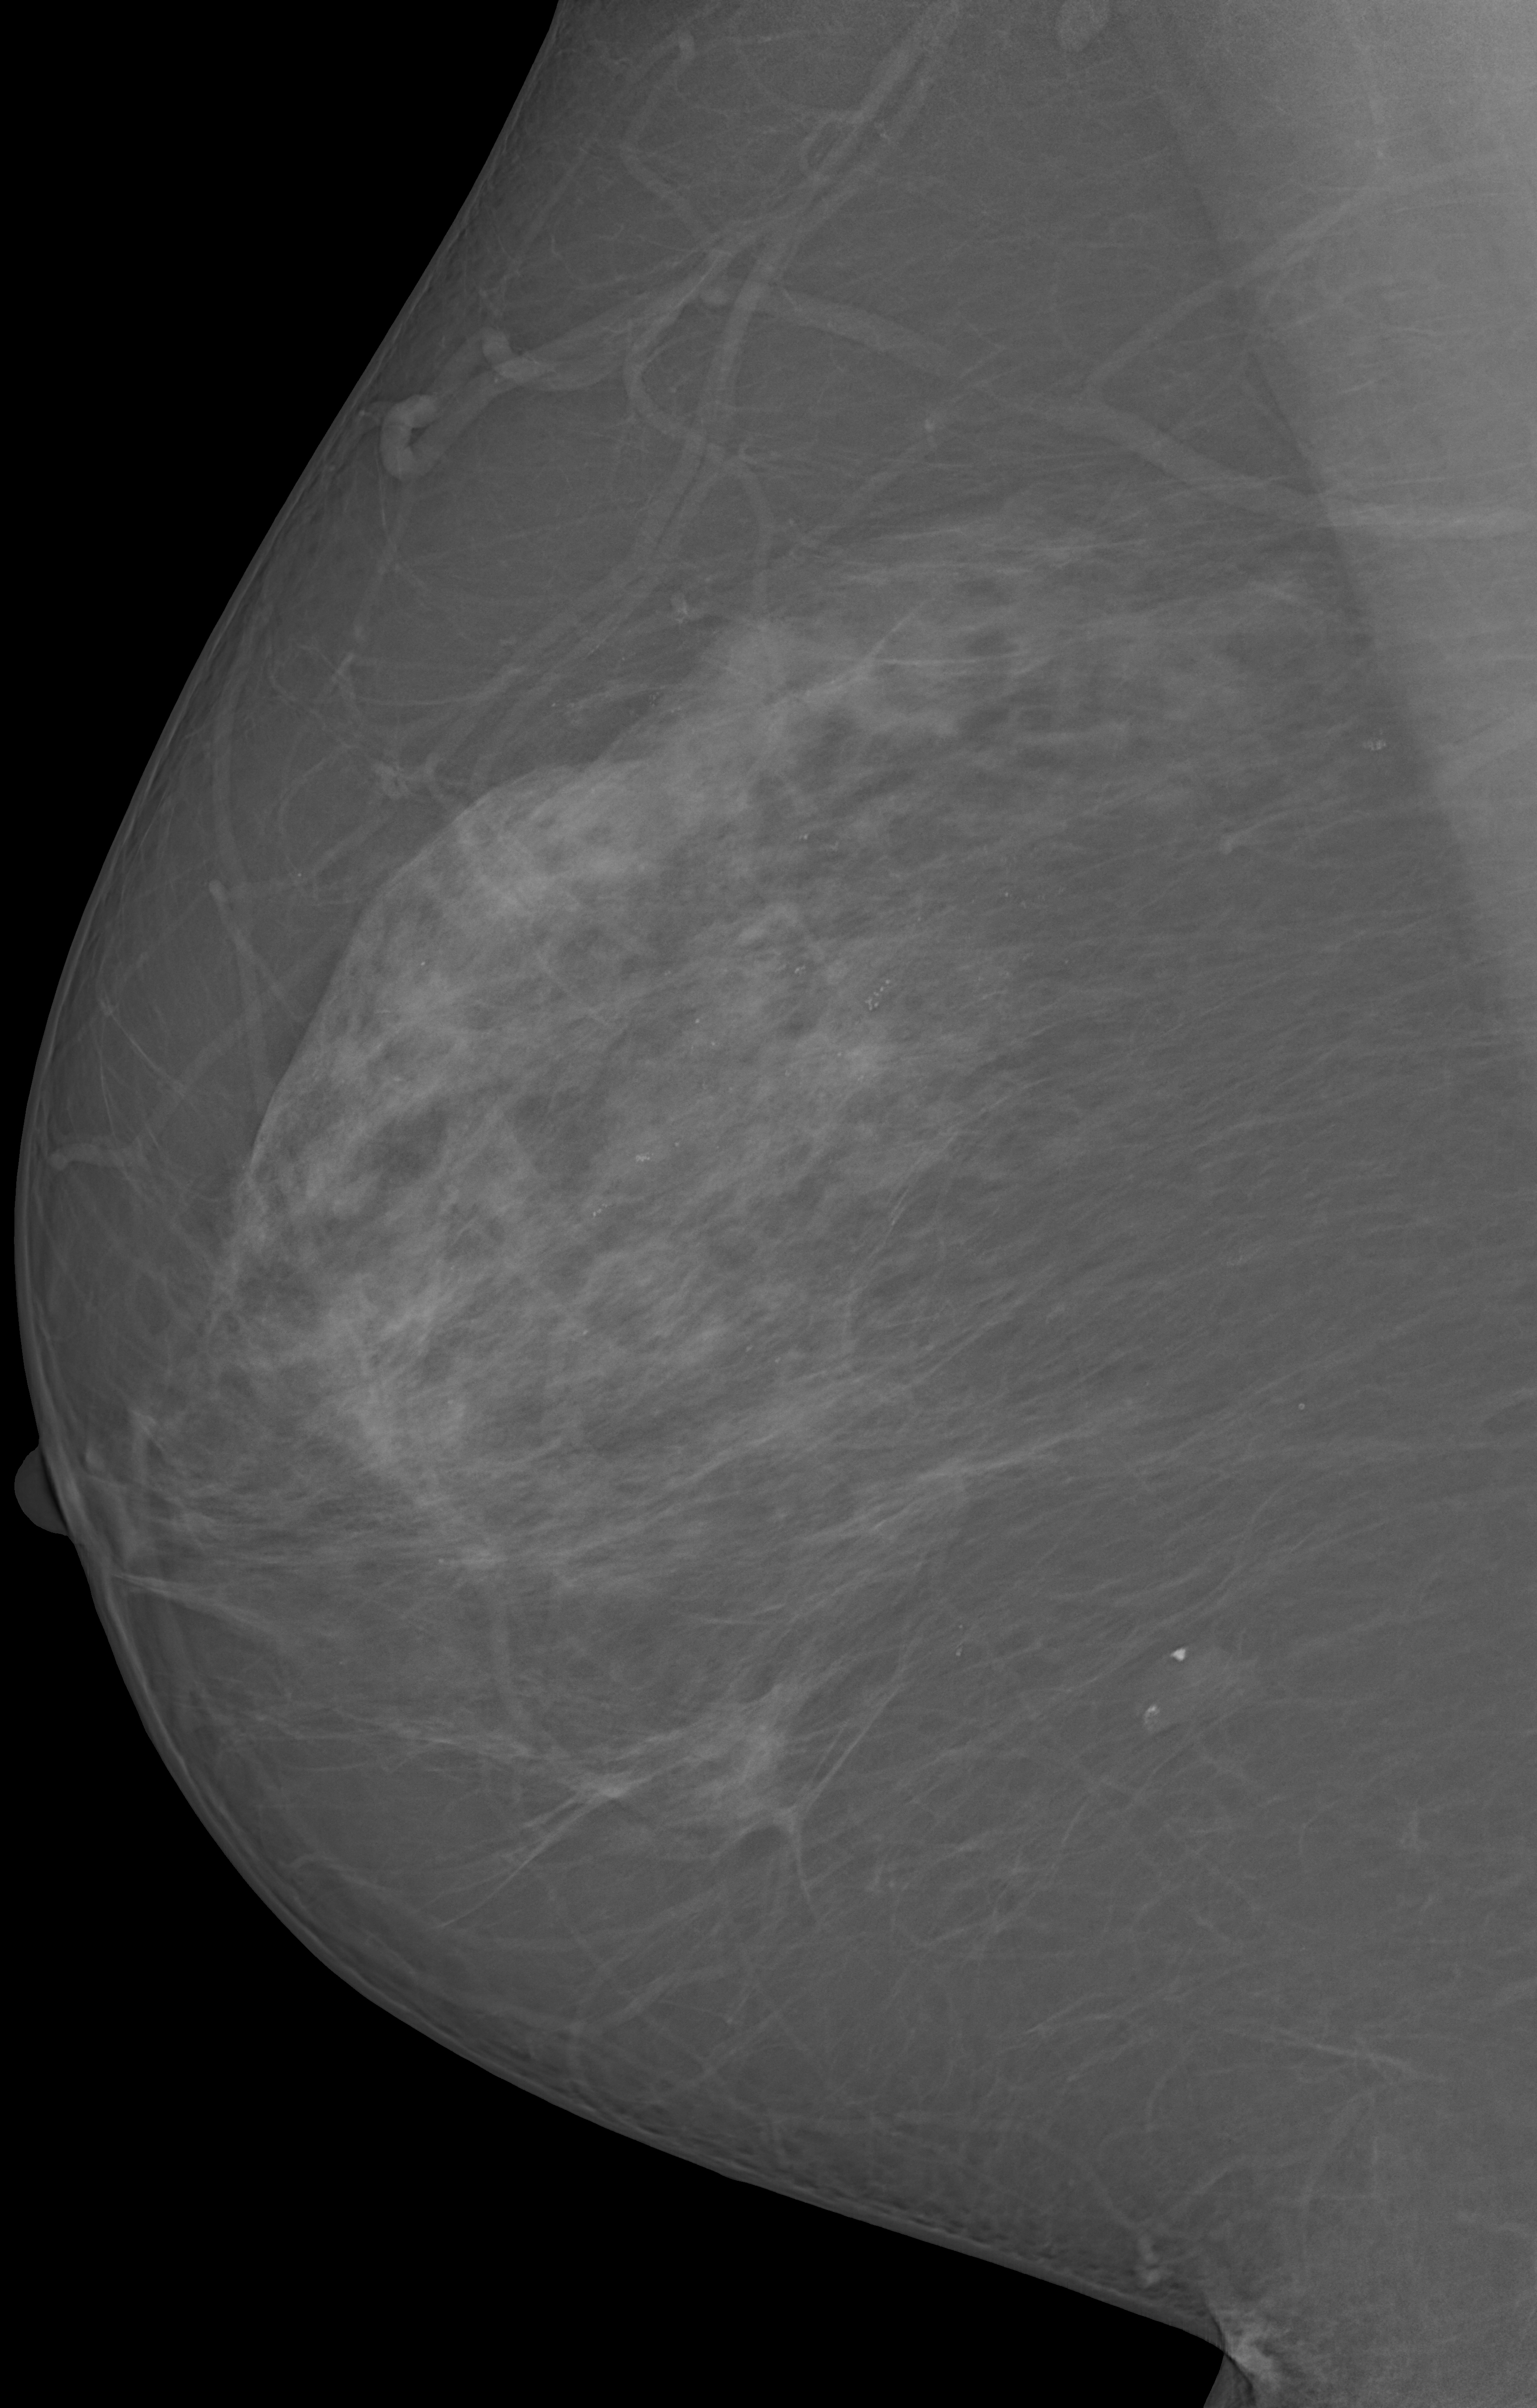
MLO view, right breast, digital mammogram.
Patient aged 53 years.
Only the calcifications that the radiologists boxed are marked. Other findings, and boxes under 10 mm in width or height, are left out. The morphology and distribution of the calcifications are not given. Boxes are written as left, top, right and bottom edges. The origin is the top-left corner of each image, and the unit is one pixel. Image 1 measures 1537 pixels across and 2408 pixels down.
Marked in image 1: microcalcifications, at {"left": 550, "top": 892, "right": 1004, "bottom": 1267}.
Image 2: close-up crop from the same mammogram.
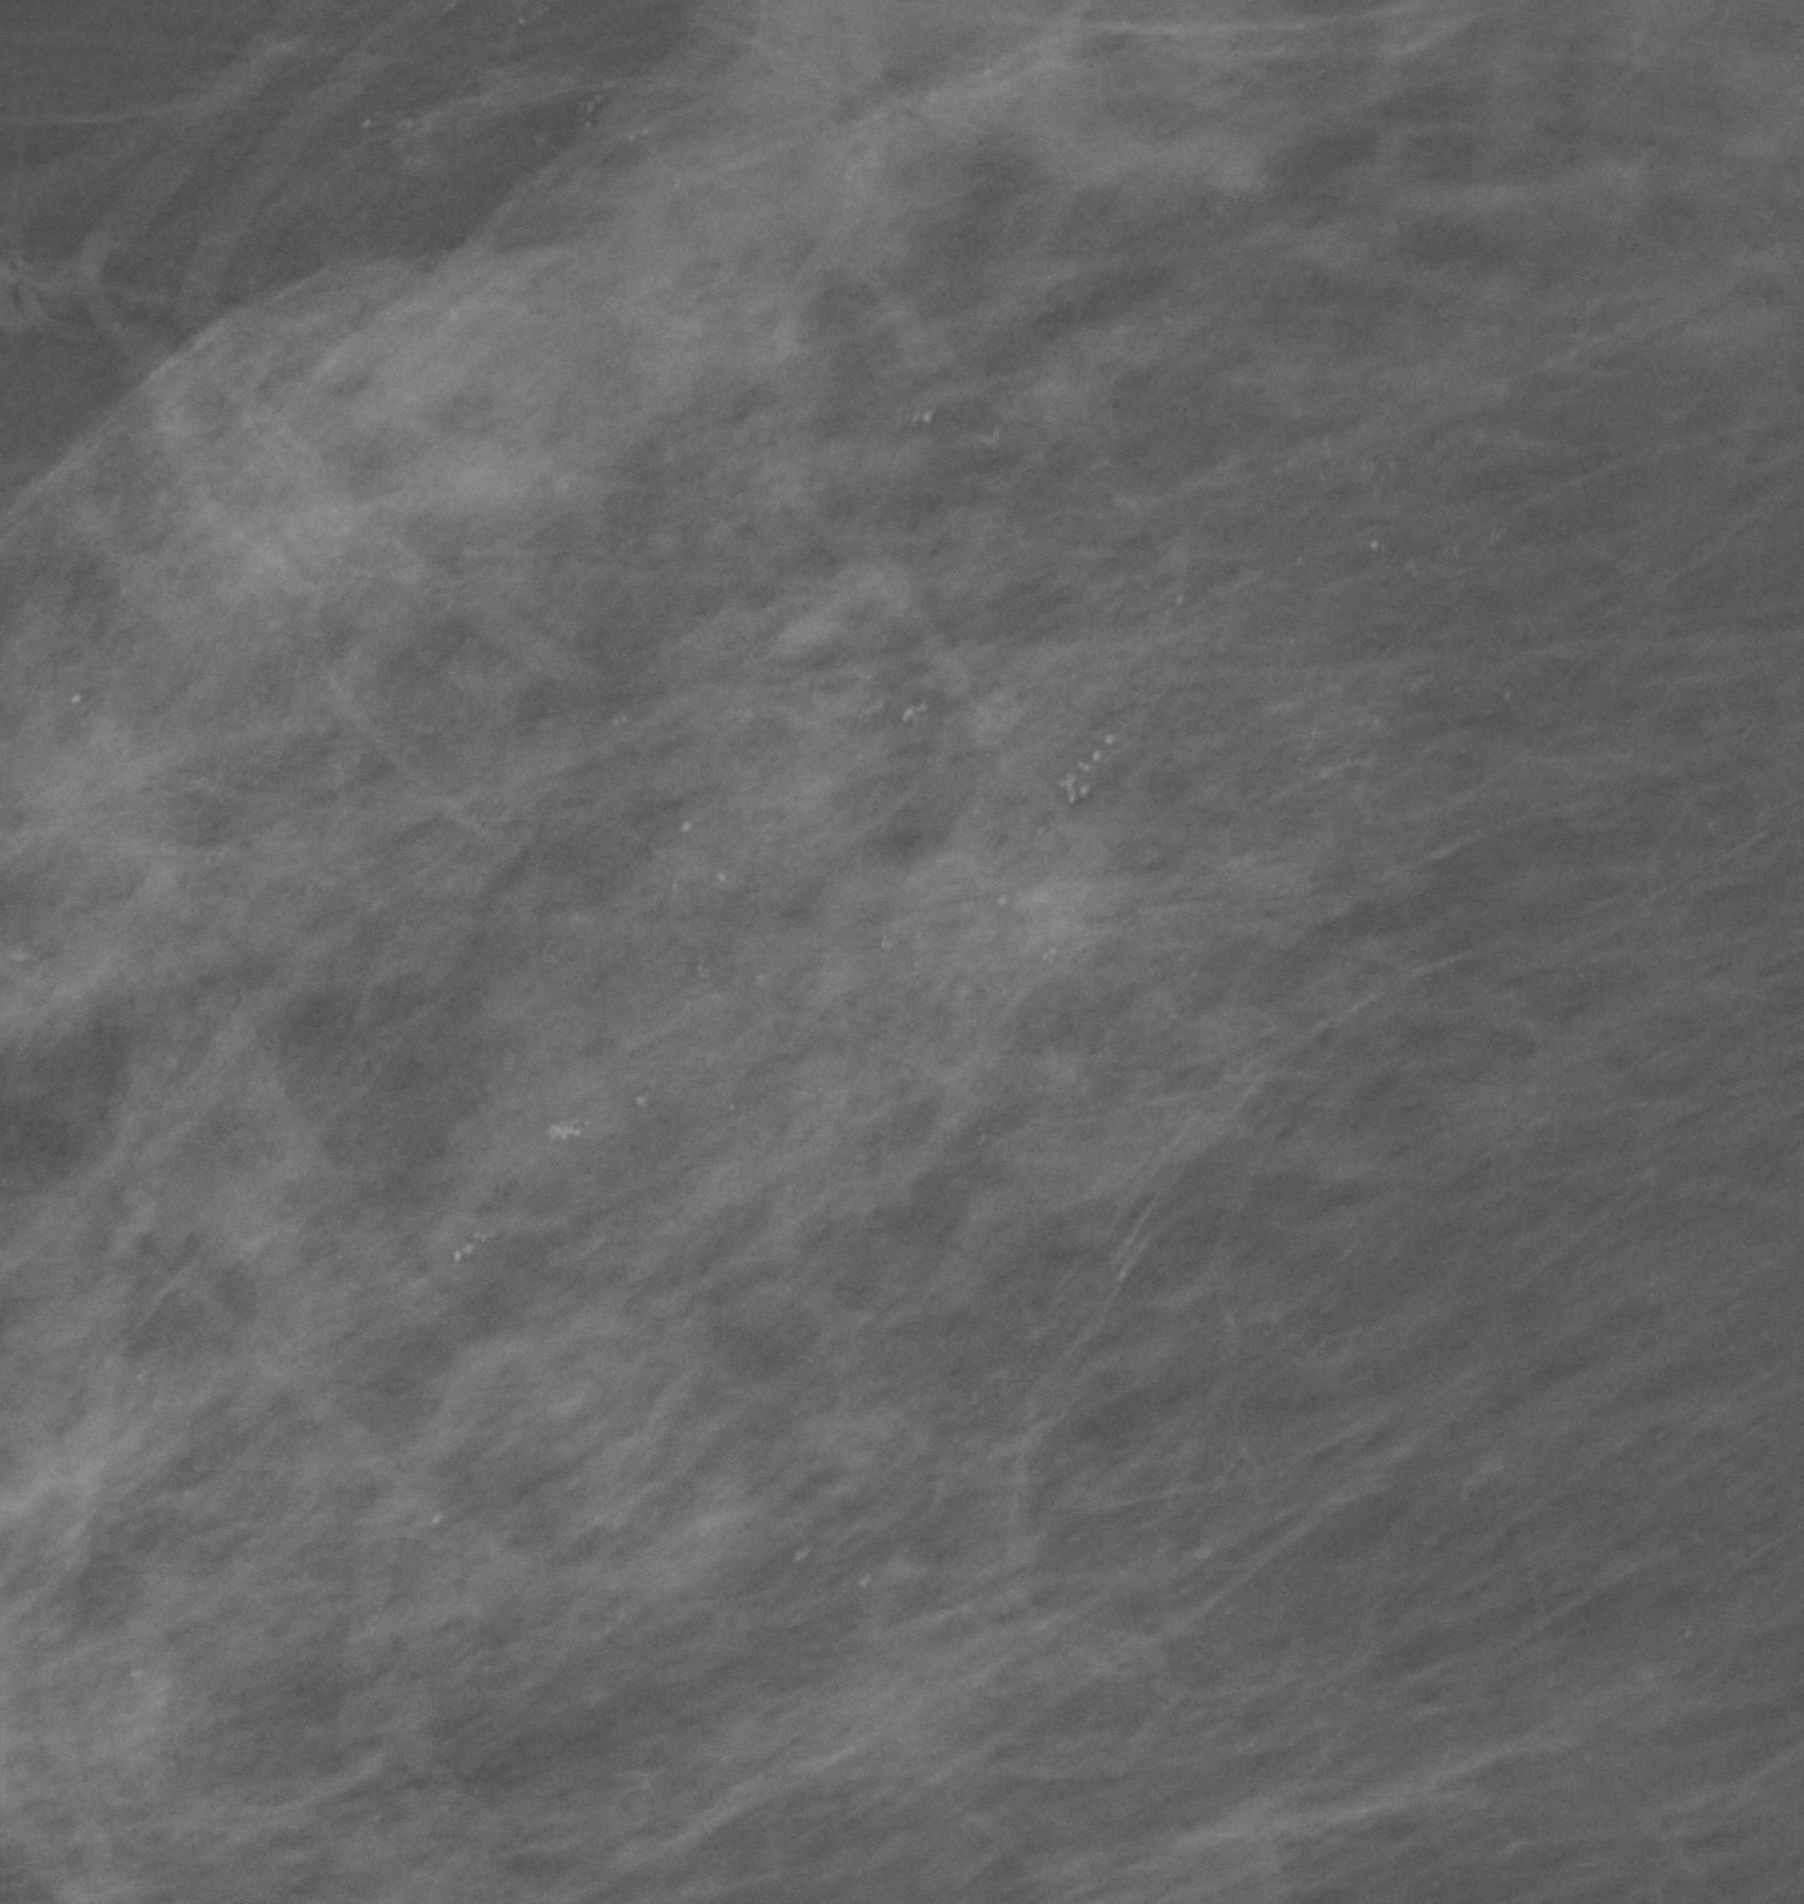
Marked in image 2: microcalcifications, at {"left": 358, "top": 539, "right": 1368, "bottom": 1374}.